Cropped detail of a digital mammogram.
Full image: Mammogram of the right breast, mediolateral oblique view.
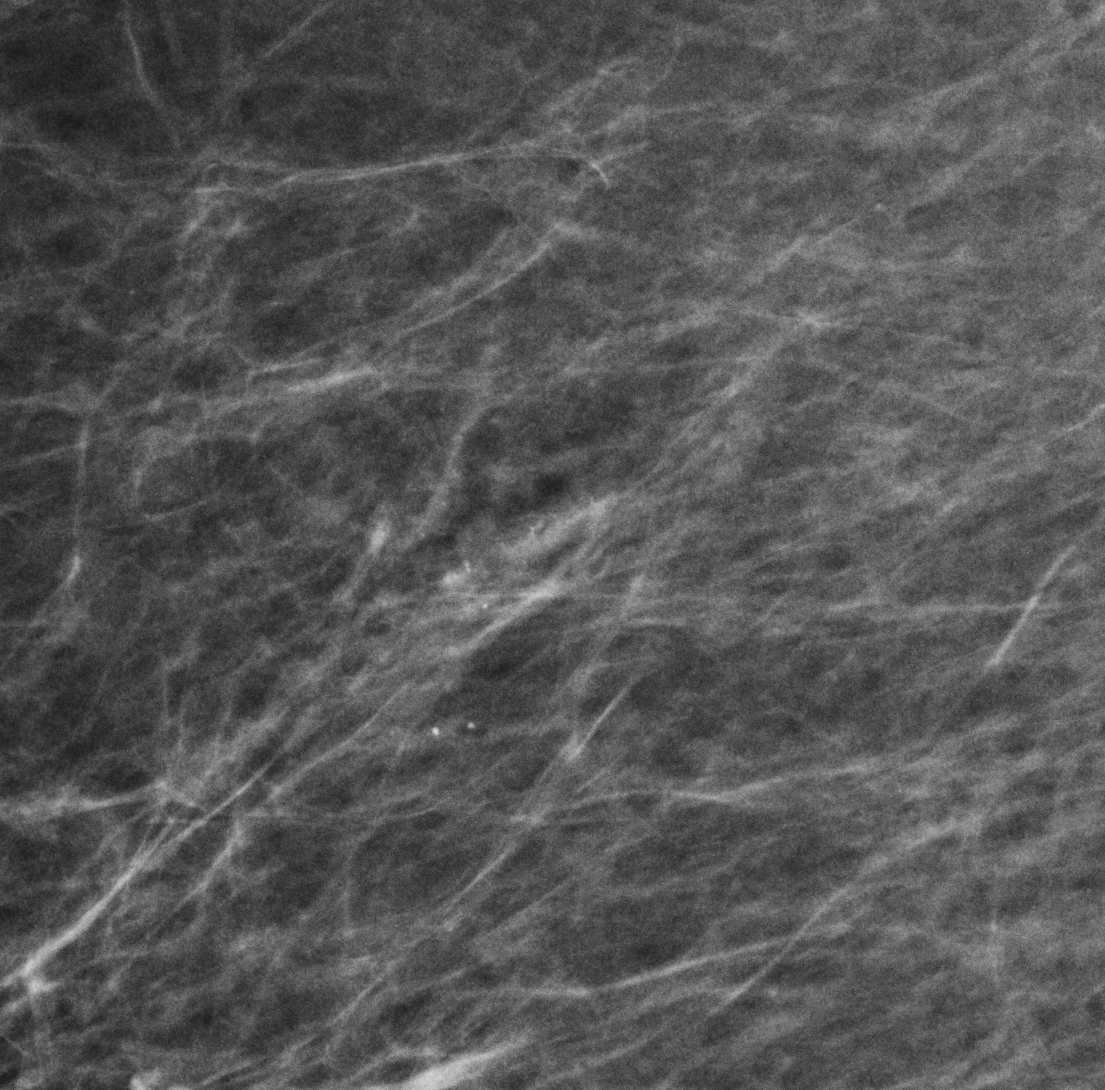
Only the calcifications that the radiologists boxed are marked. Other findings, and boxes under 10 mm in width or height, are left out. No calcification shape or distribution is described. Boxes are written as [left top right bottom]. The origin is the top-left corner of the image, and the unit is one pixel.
Marked microcalcifications: [326 469 664 682]